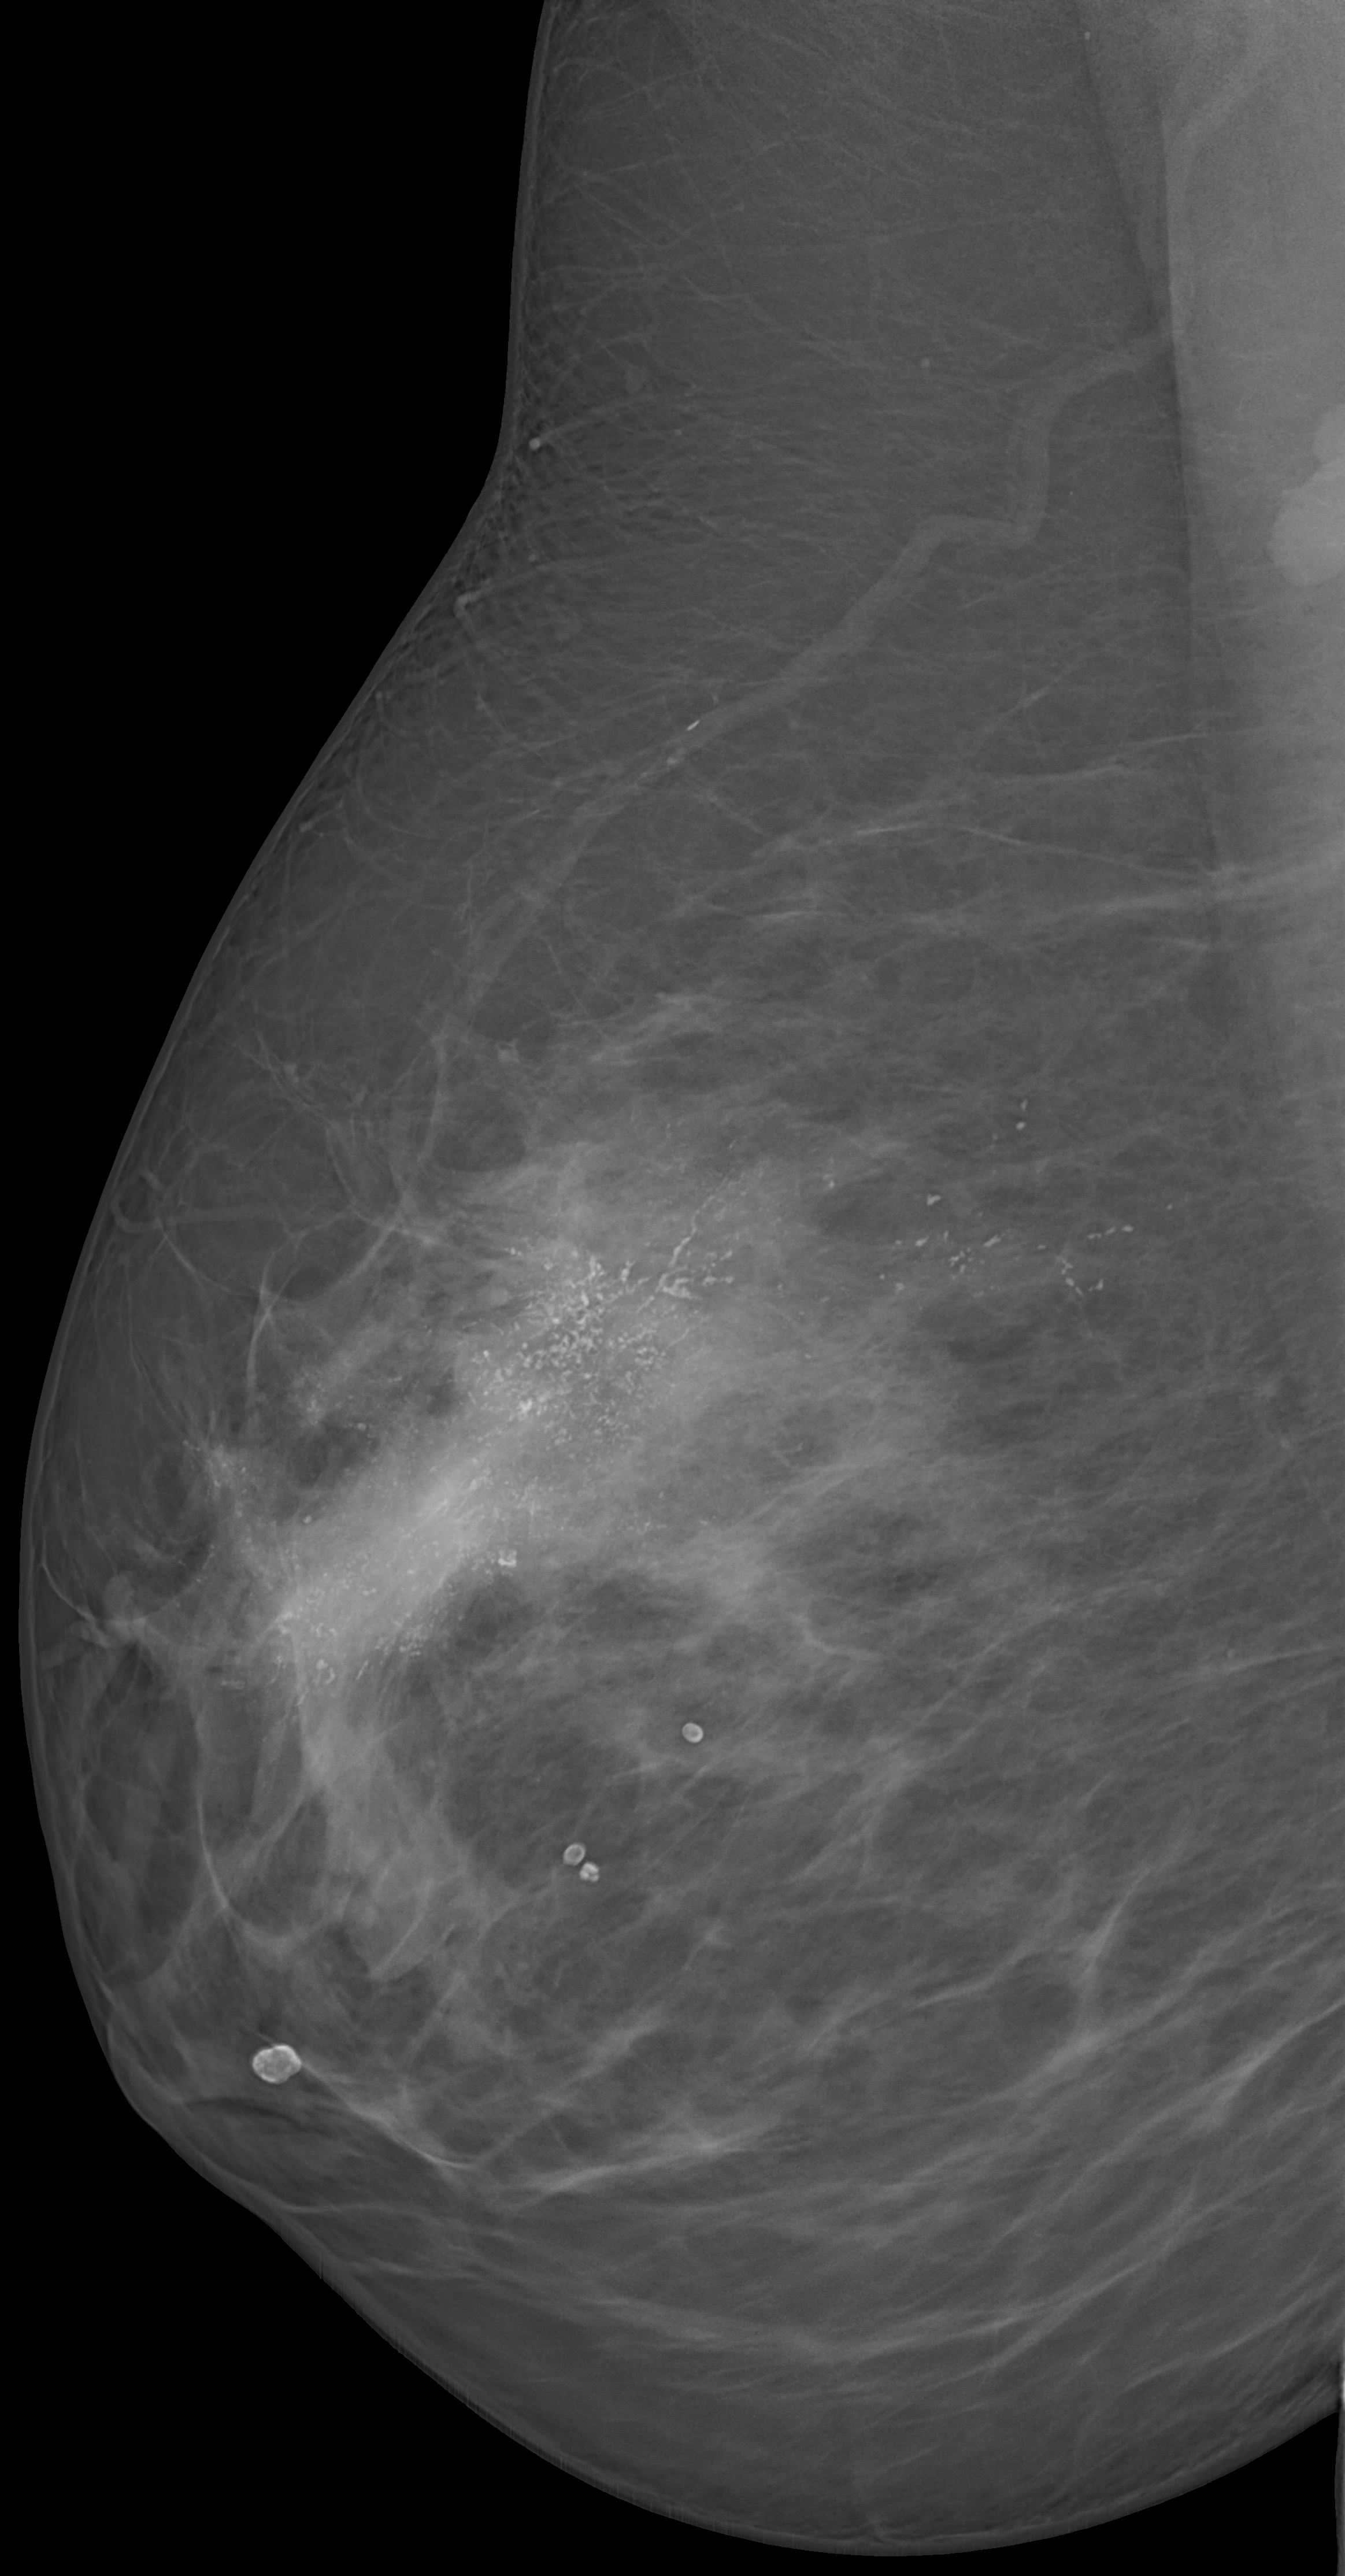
Mammogram of the right breast, MLO view.
The image comes from a Philips system.
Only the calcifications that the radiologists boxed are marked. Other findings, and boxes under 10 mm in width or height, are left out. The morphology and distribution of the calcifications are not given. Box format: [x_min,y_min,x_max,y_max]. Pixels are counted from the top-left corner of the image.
Microcalcifications are marked (one box): [176,1116,1154,1744].